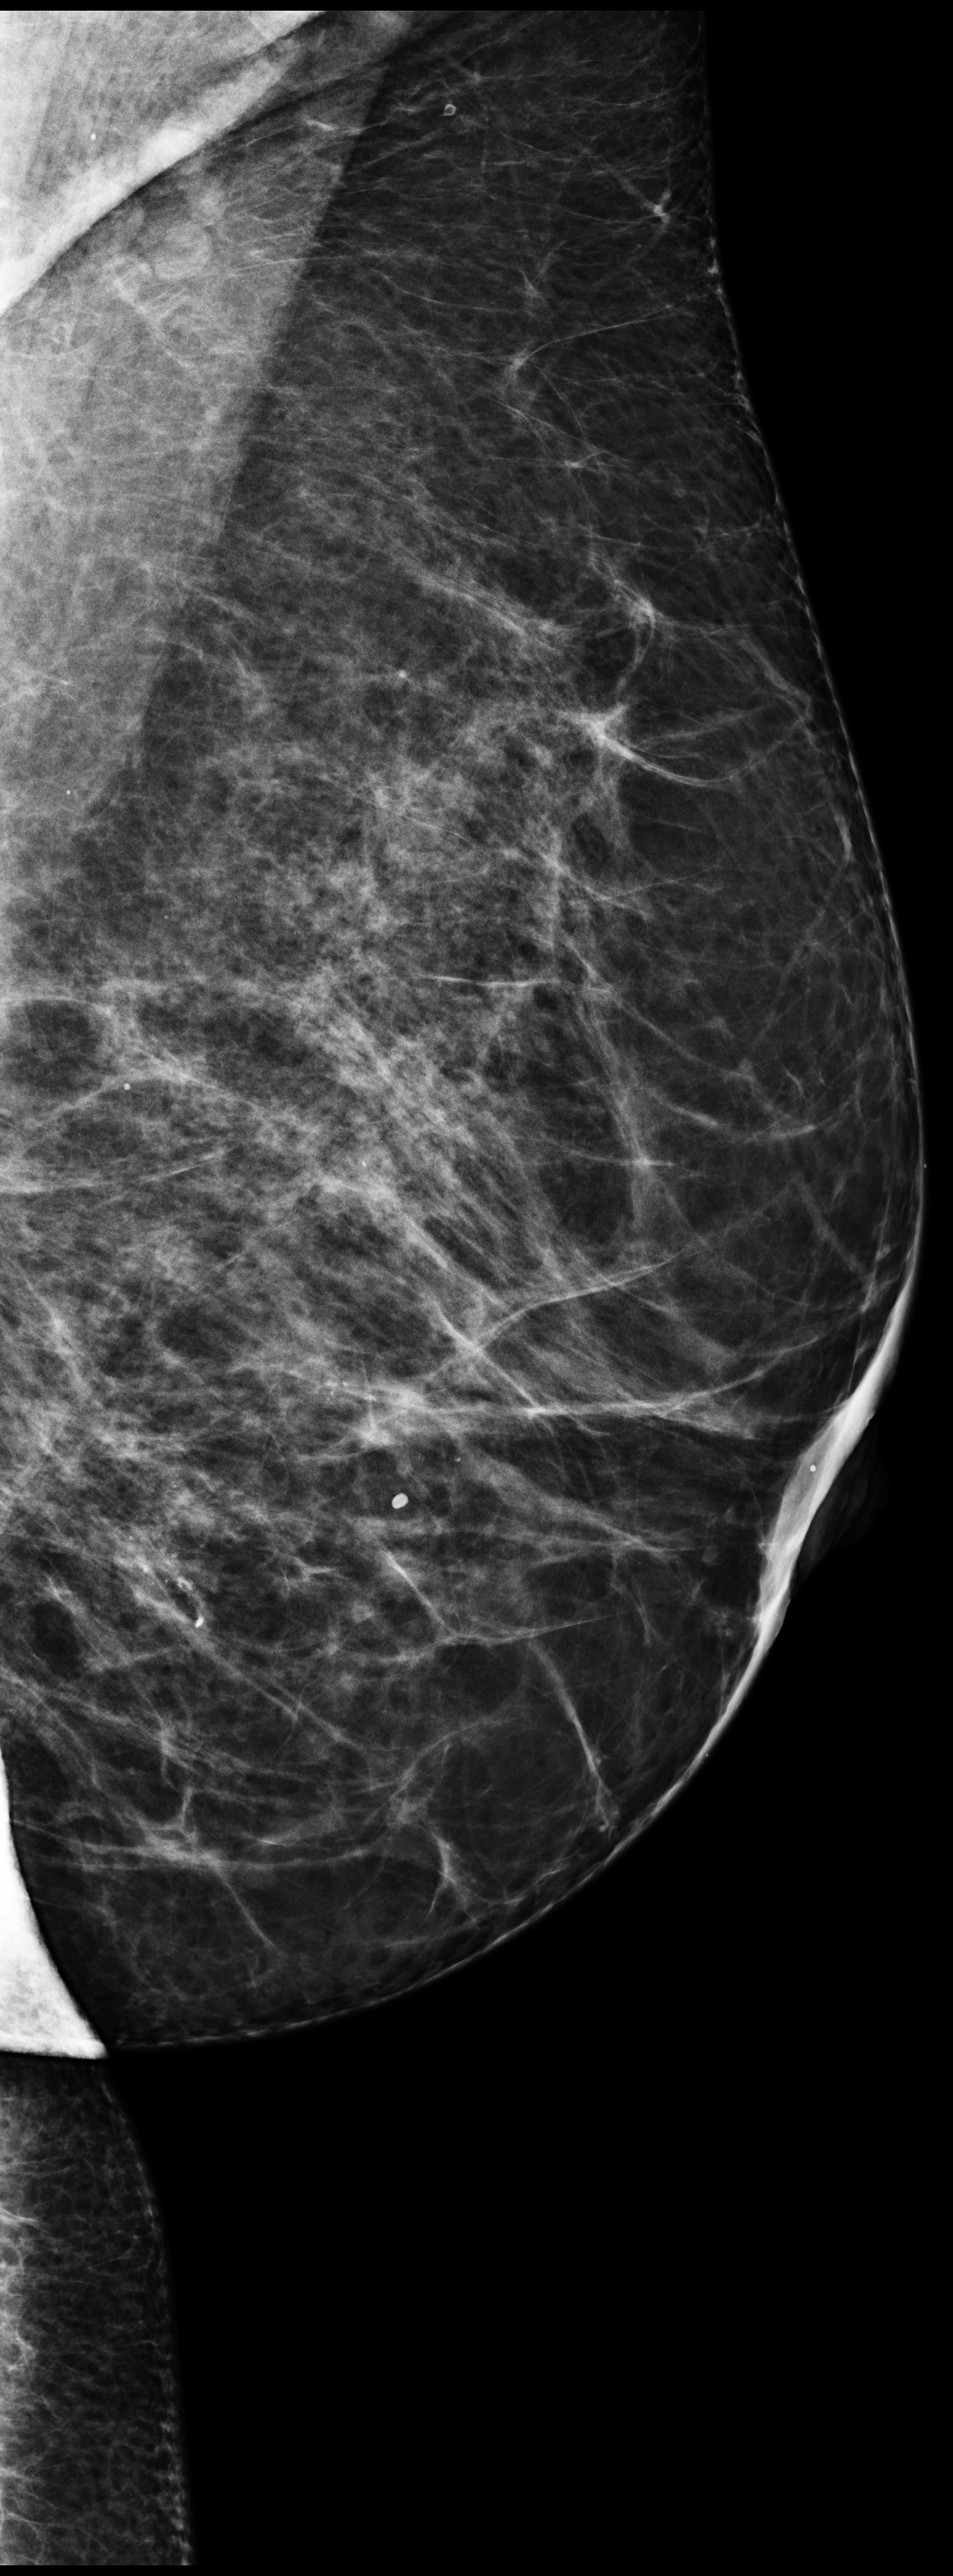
Examination: mammography. Left breast, MLO view.
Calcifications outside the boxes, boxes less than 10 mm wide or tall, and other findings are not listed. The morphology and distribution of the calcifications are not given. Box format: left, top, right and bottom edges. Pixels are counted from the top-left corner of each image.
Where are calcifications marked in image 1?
In image 1, two boxes mark calcifications, at {"left": 88, "top": 1454, "right": 287, "bottom": 1644} and {"left": 272, "top": 1336, "right": 434, "bottom": 1428}.
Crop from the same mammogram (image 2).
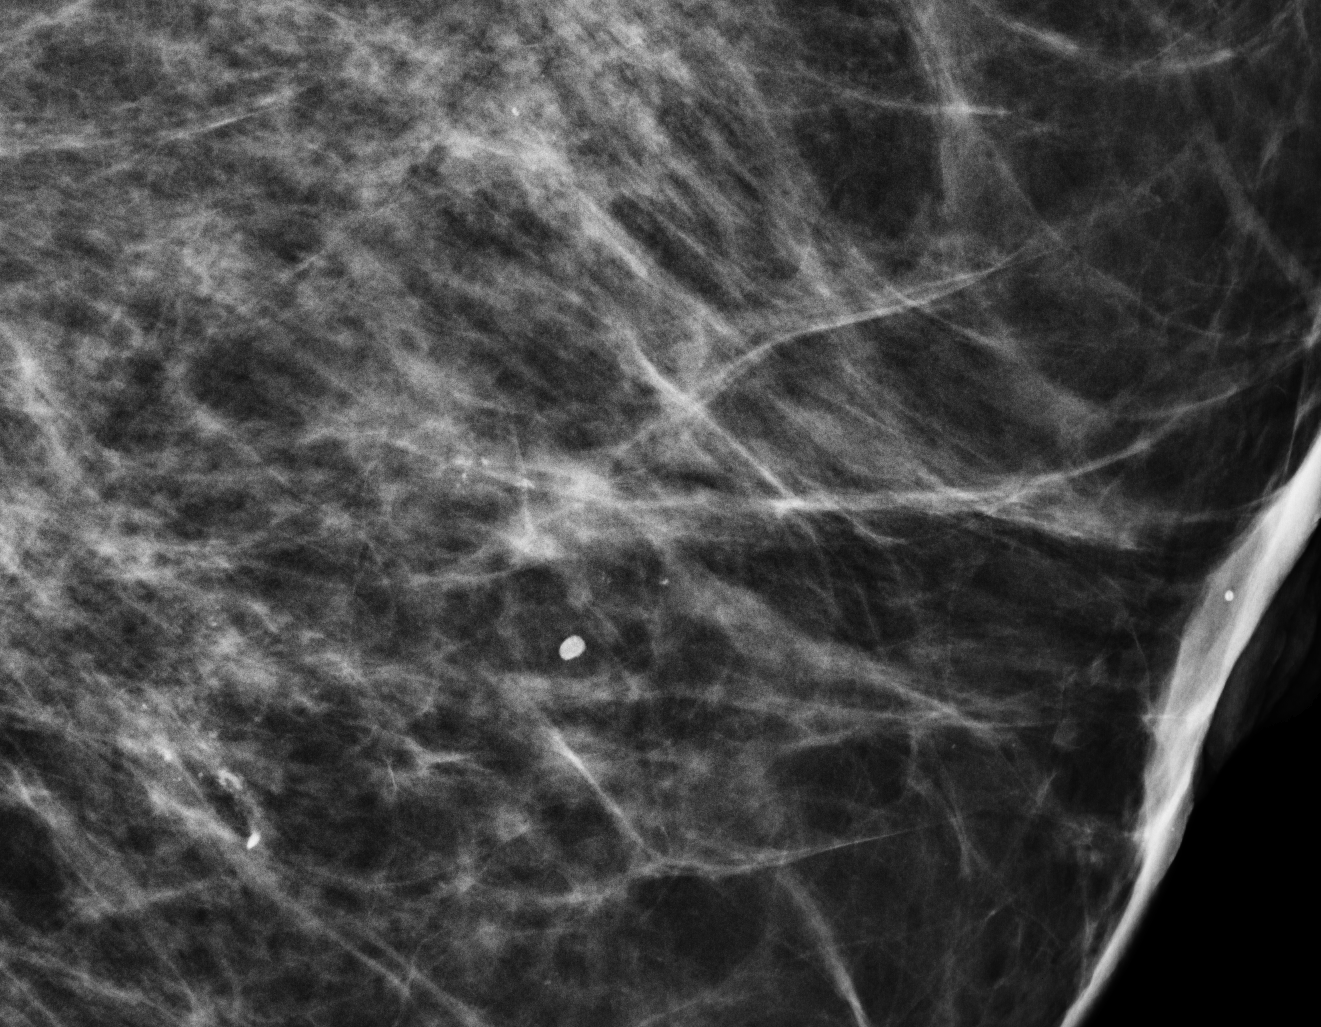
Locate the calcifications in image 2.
Calcifications are marked in image 2 (two boxes): {"left": 76, "top": 573, "right": 393, "bottom": 875} and {"left": 368, "top": 386, "right": 626, "bottom": 531}.